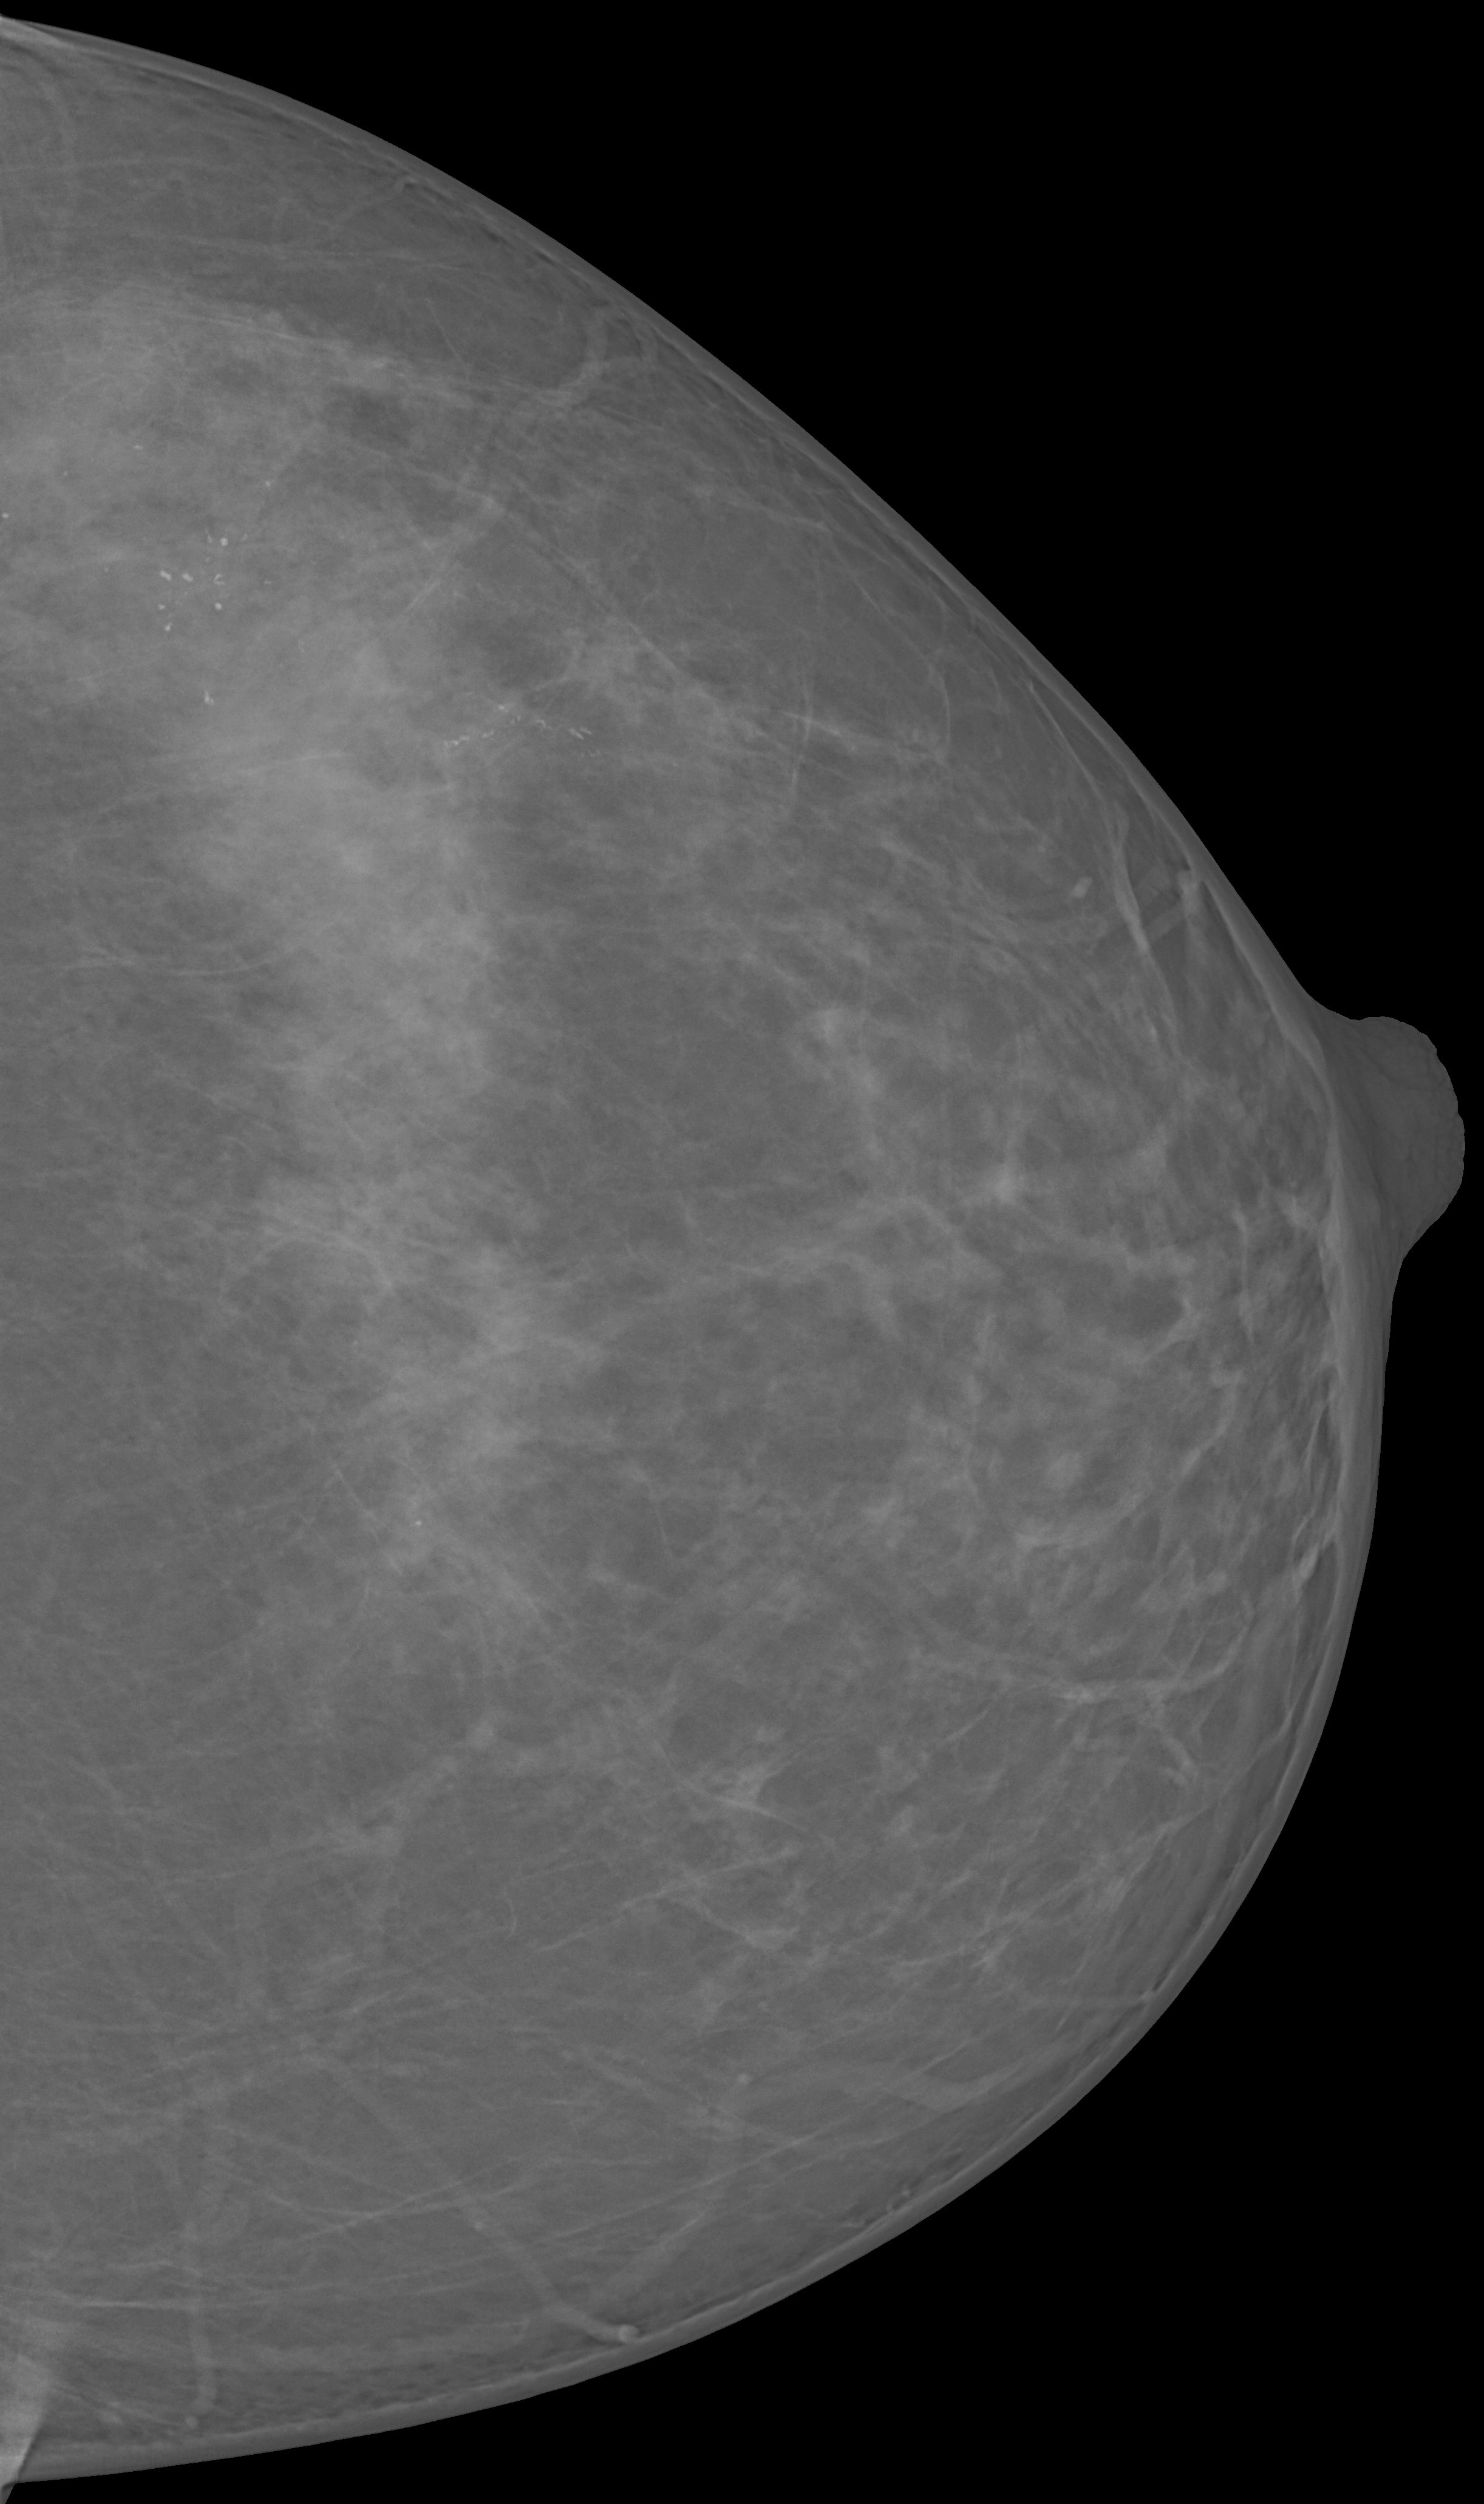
Digital mammography, left breast, CC projection.
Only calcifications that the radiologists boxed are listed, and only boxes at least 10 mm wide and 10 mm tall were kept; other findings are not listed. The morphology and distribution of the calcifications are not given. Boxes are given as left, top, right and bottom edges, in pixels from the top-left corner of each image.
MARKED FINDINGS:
The radiologists marked calcifications in image 1: {"left": 50, "top": 468, "right": 630, "bottom": 783}.
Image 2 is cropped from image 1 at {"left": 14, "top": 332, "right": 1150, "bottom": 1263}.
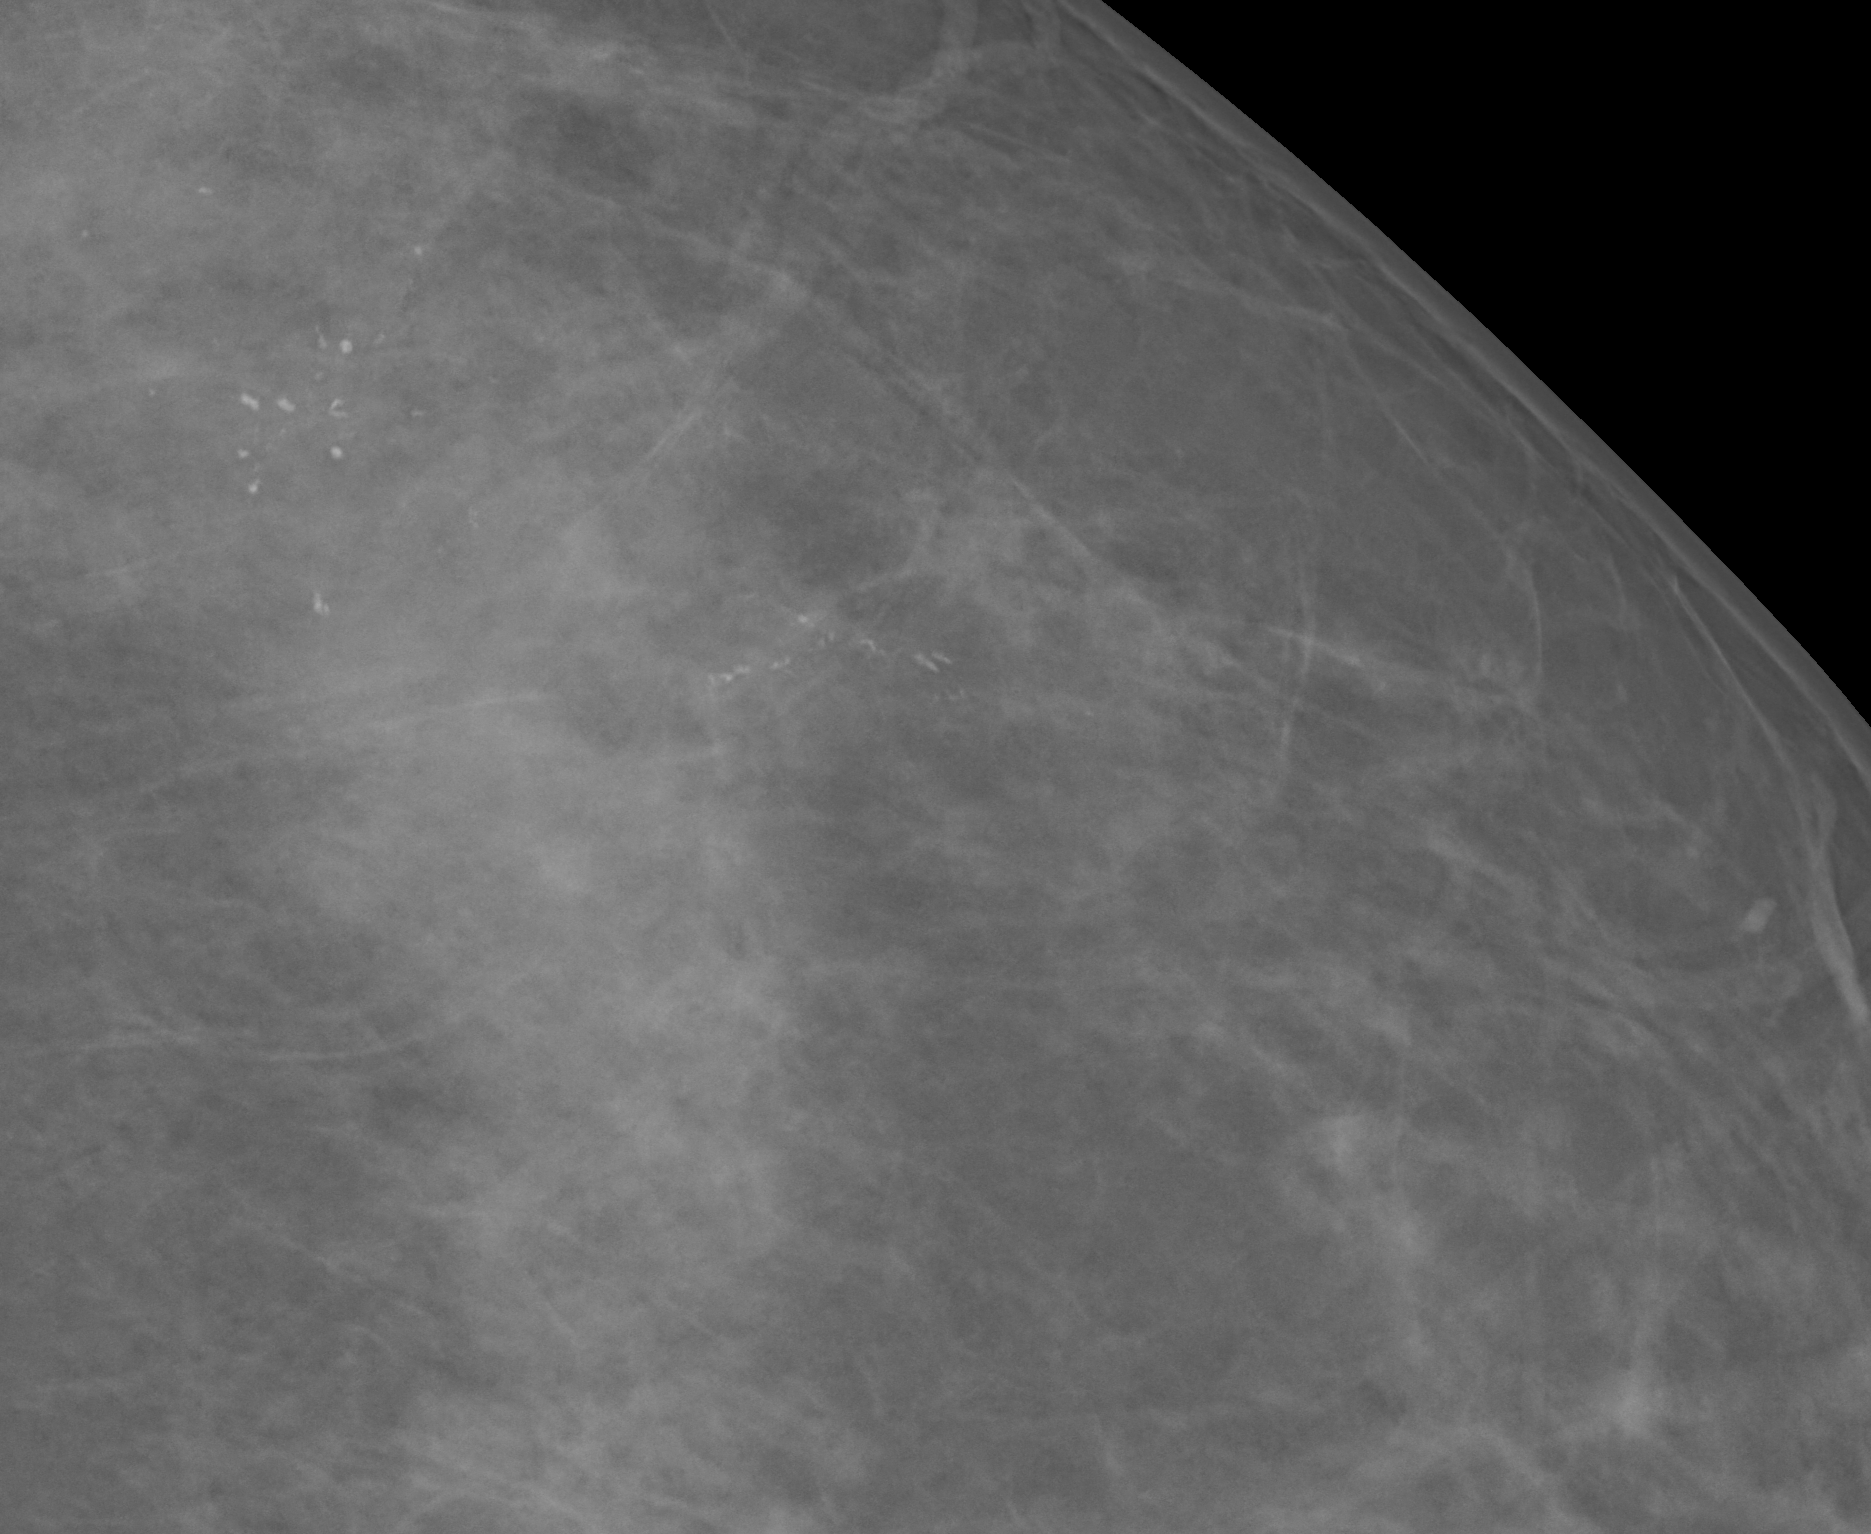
The marked calcifications lie within {"left": 59, "top": 225, "right": 1014, "bottom": 744} in image 2.